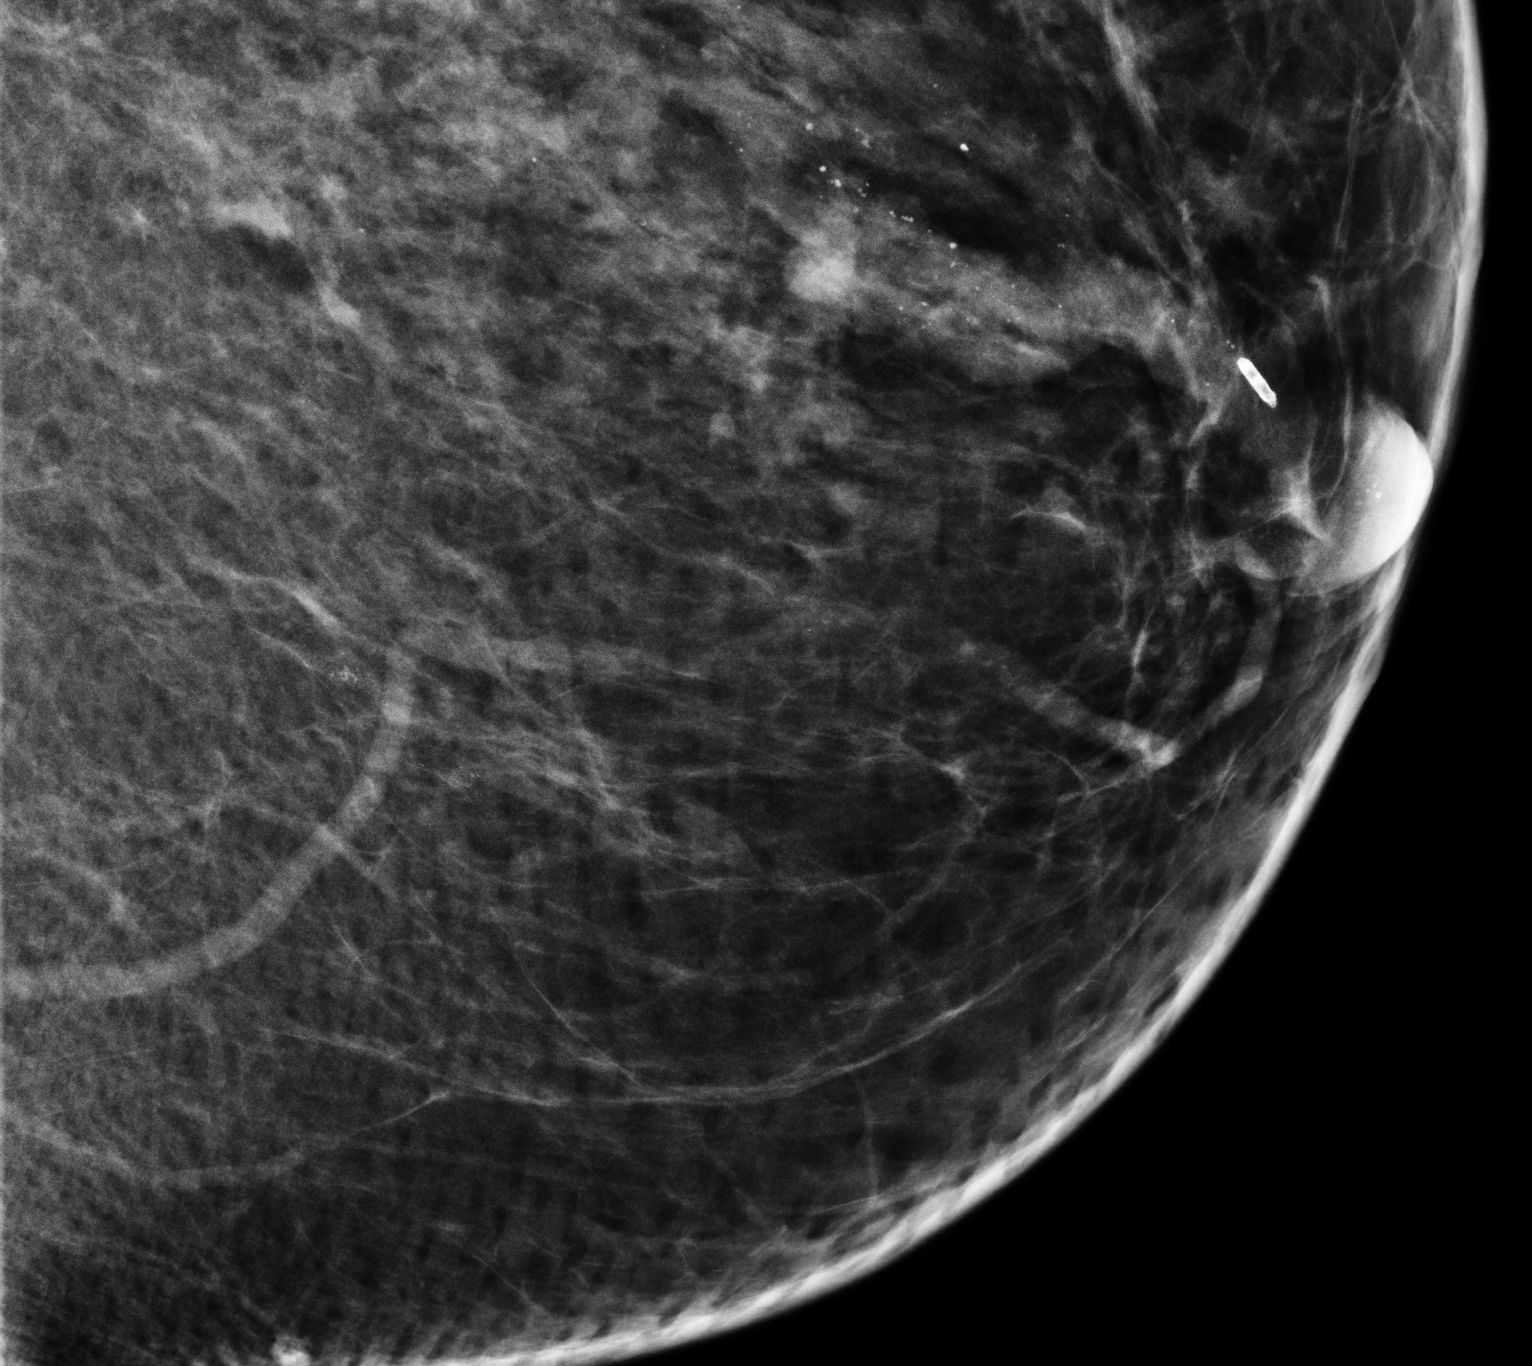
Close-up crop from a mammogram.
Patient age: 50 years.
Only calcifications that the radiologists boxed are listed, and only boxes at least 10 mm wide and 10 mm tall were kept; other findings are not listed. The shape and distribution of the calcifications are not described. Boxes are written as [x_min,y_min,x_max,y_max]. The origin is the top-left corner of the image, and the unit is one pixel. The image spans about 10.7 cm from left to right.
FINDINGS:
Microcalcifications are marked (two boxes): [303,626,496,795] and [640,67,1234,408].
The boxes measure about 14 x 12 mm and 42 x 24 mm (width x height).